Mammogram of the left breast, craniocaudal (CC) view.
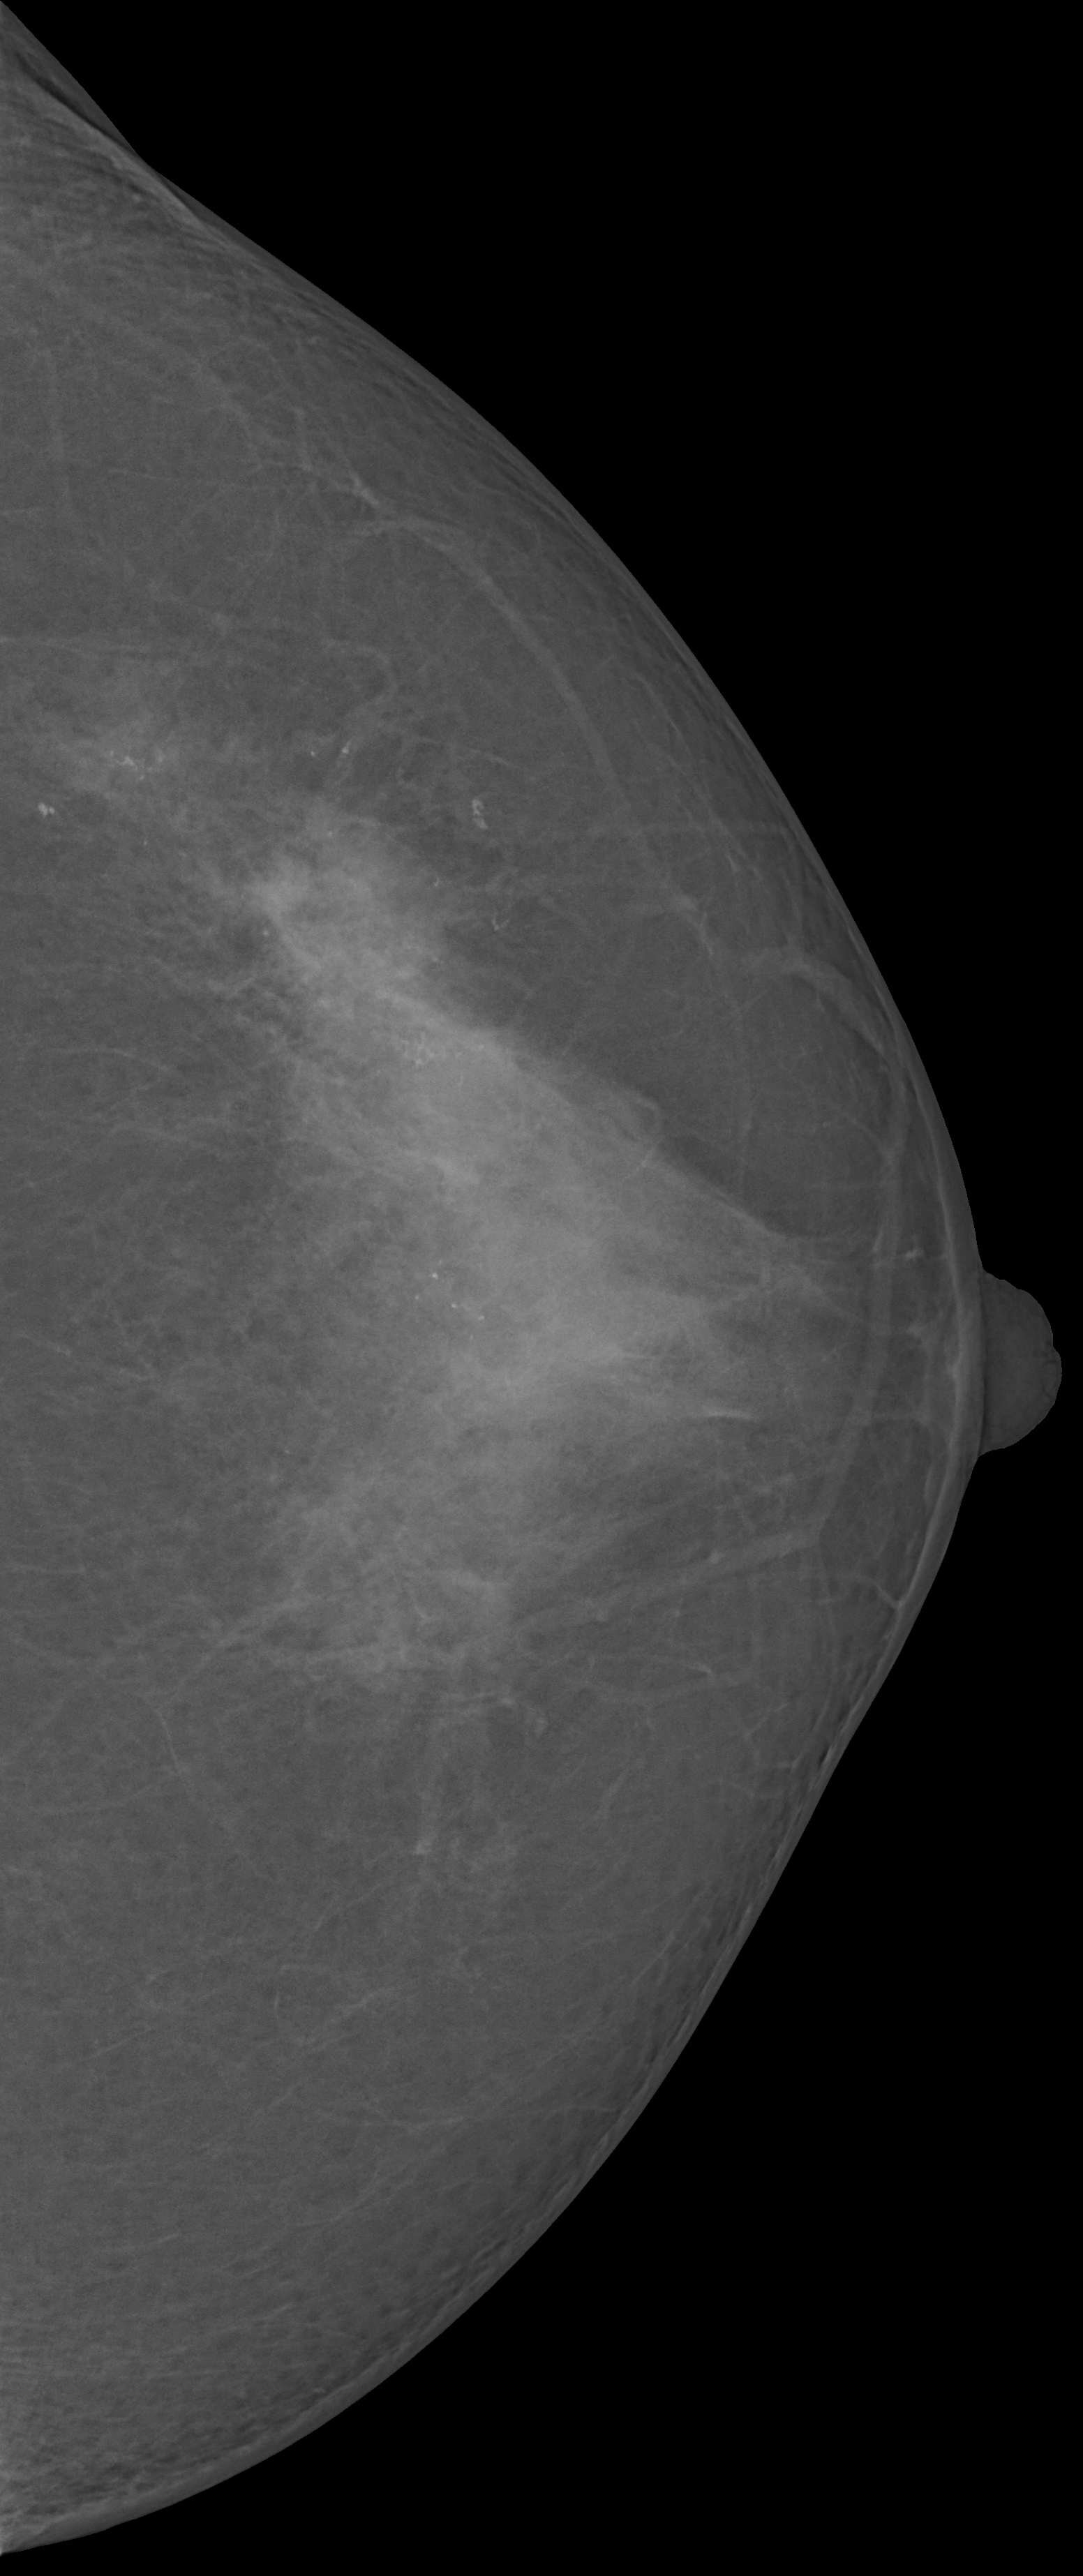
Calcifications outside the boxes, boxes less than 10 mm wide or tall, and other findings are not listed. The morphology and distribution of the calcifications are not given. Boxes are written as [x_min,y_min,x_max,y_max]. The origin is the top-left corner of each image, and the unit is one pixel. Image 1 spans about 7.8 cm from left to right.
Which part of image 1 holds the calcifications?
The radiologists marked calcifications in image 1: [294,986,544,1358].
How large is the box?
Size of the box: about 18 x 27 mm (width x height).
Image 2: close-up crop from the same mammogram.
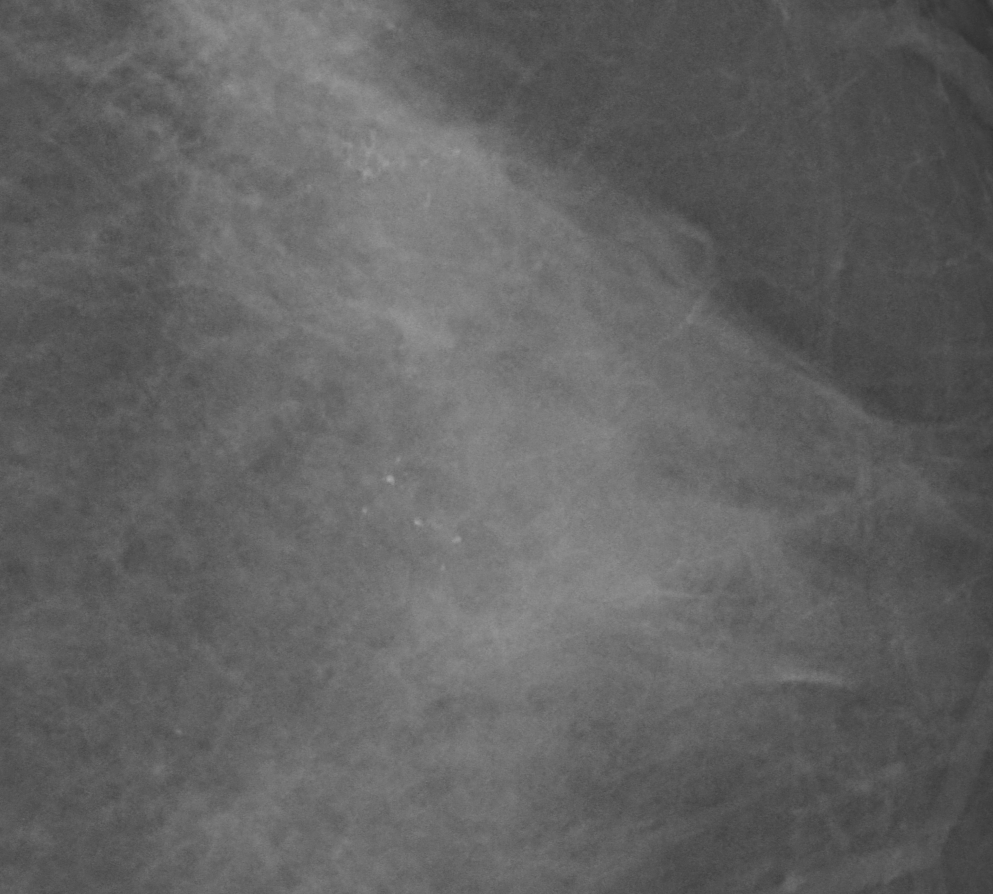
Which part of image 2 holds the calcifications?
Within this crop (image 2) the box around the marked calcifications lies at [189,64,547,597].